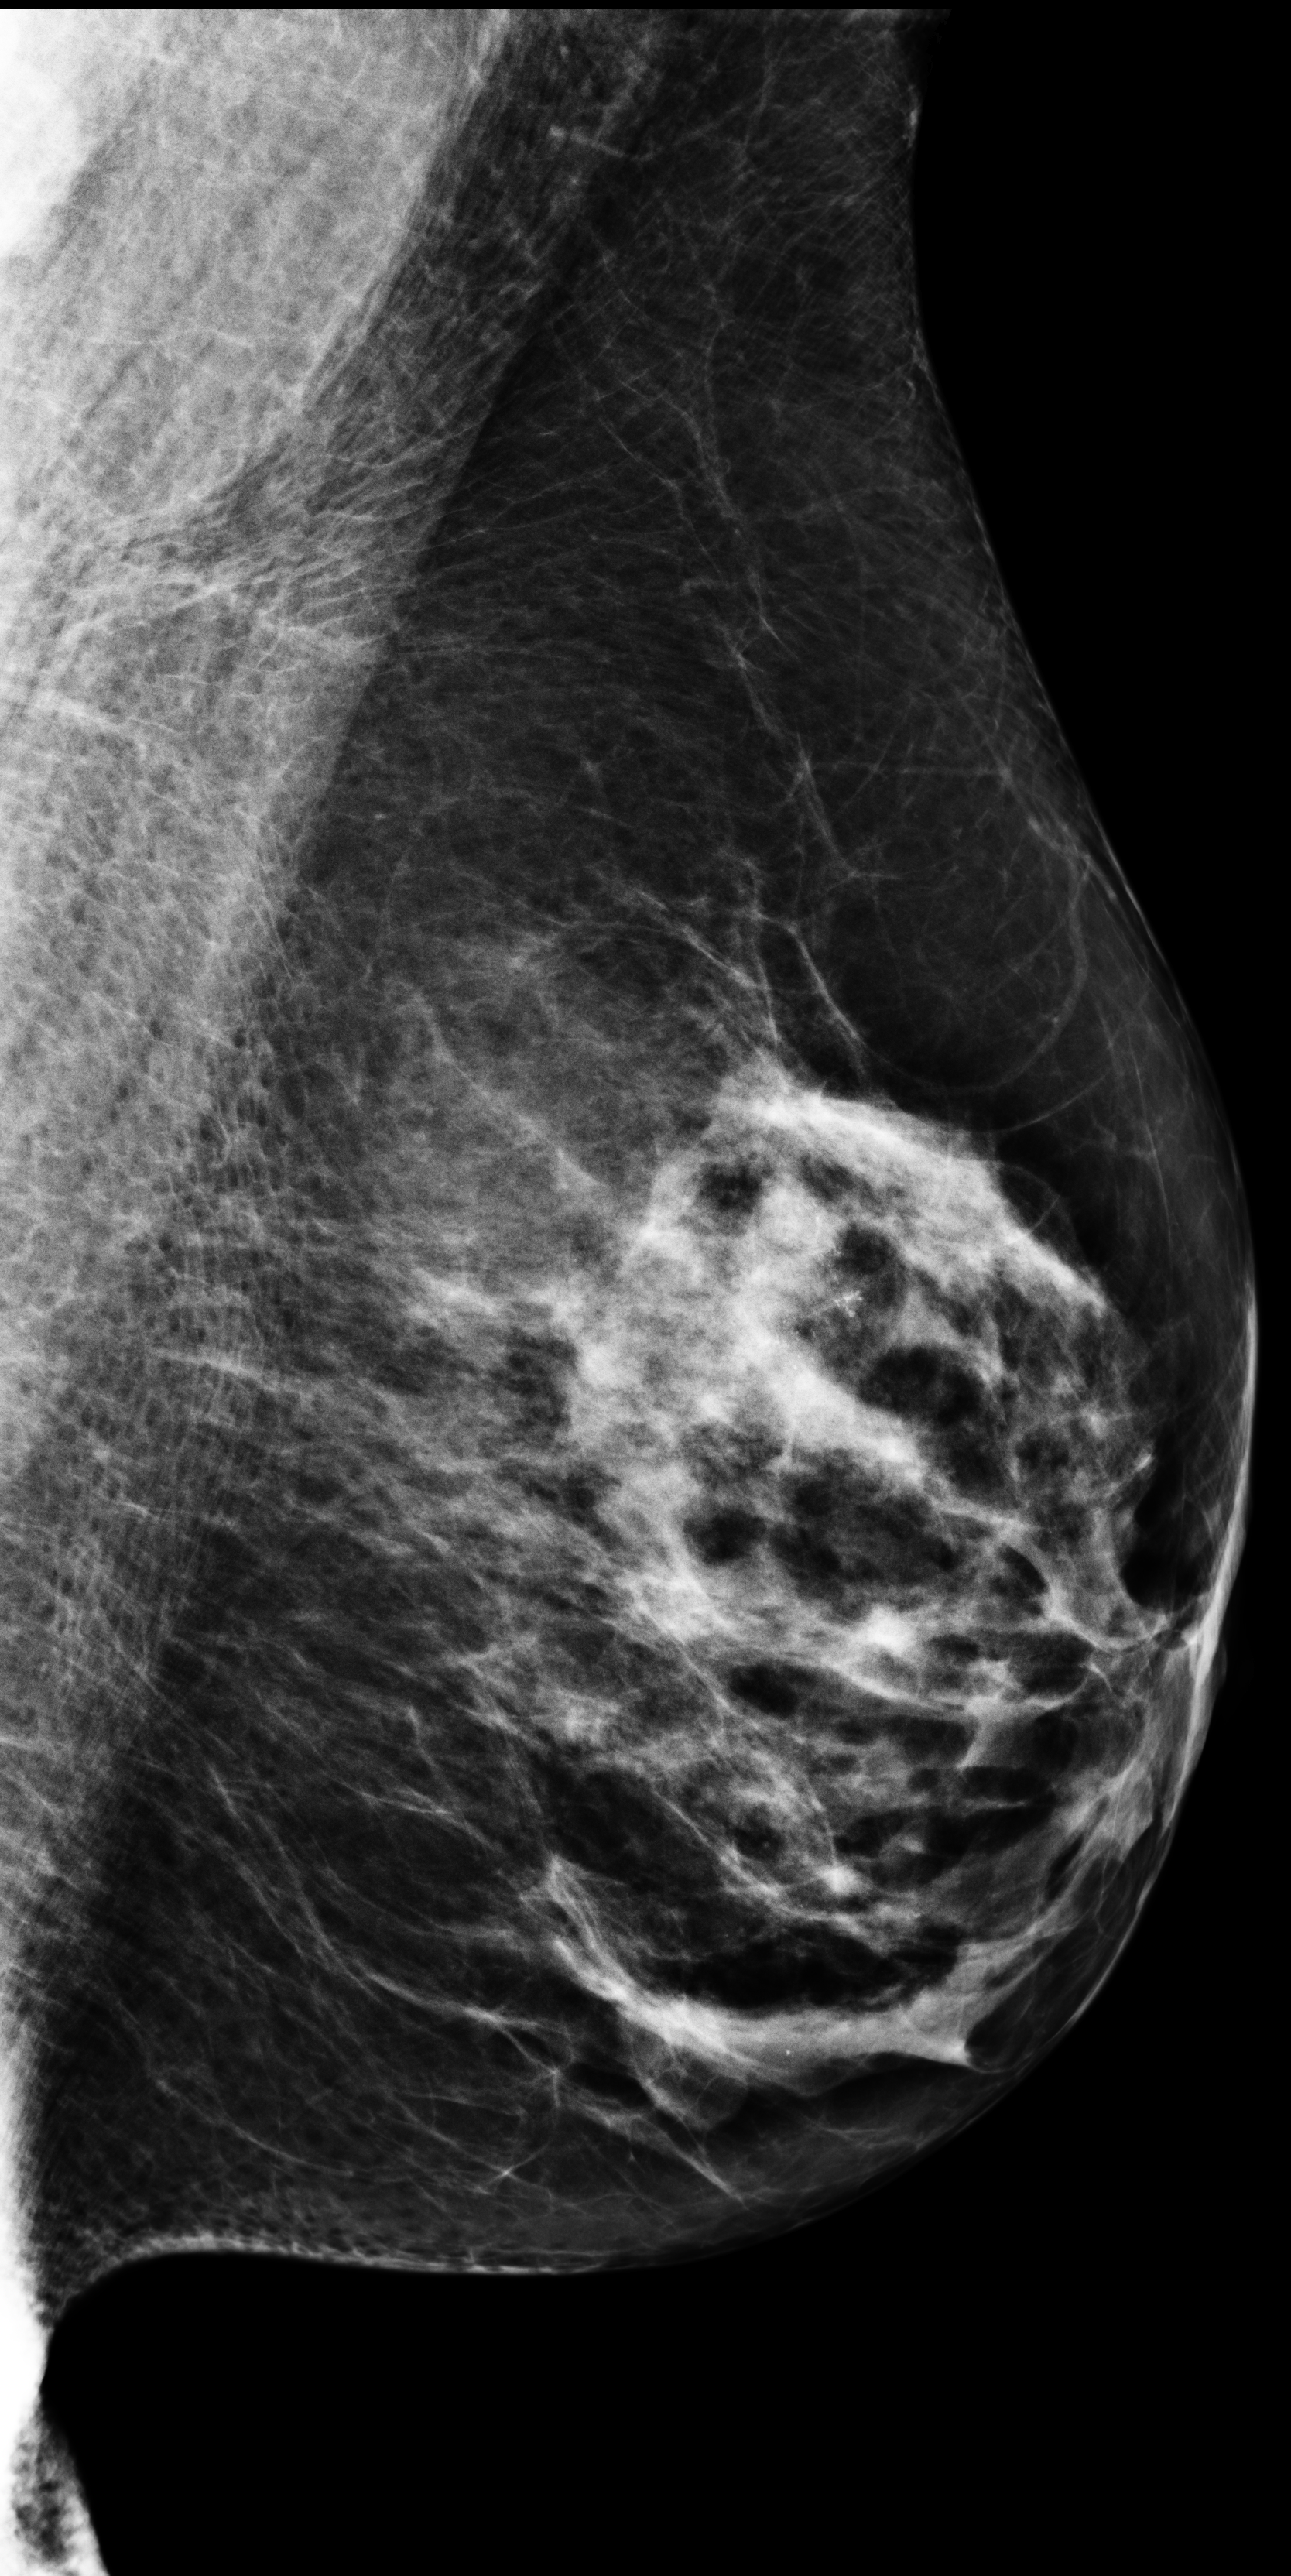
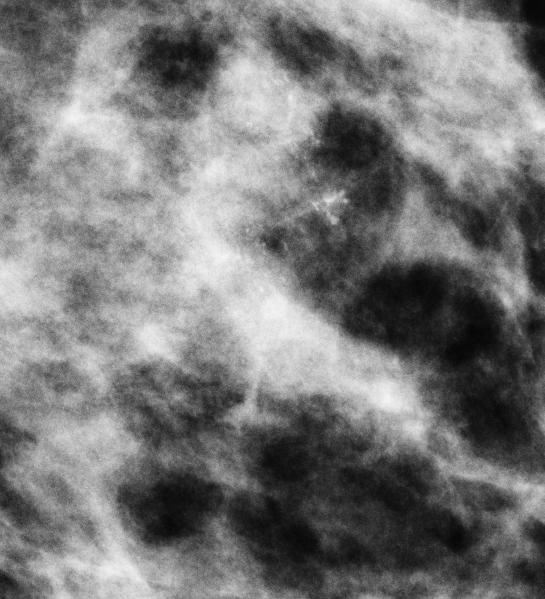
Left mediolateral oblique mammogram.
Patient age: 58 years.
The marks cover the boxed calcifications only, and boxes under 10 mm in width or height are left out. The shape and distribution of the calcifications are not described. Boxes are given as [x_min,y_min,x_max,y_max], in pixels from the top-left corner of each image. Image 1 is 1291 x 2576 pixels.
The radiologists marked calcifications in image 1: [716,1237,872,1413].
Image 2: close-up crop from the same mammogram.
Within this crop (image 2) the box around the marked calcifications lies at [159,121,360,349].